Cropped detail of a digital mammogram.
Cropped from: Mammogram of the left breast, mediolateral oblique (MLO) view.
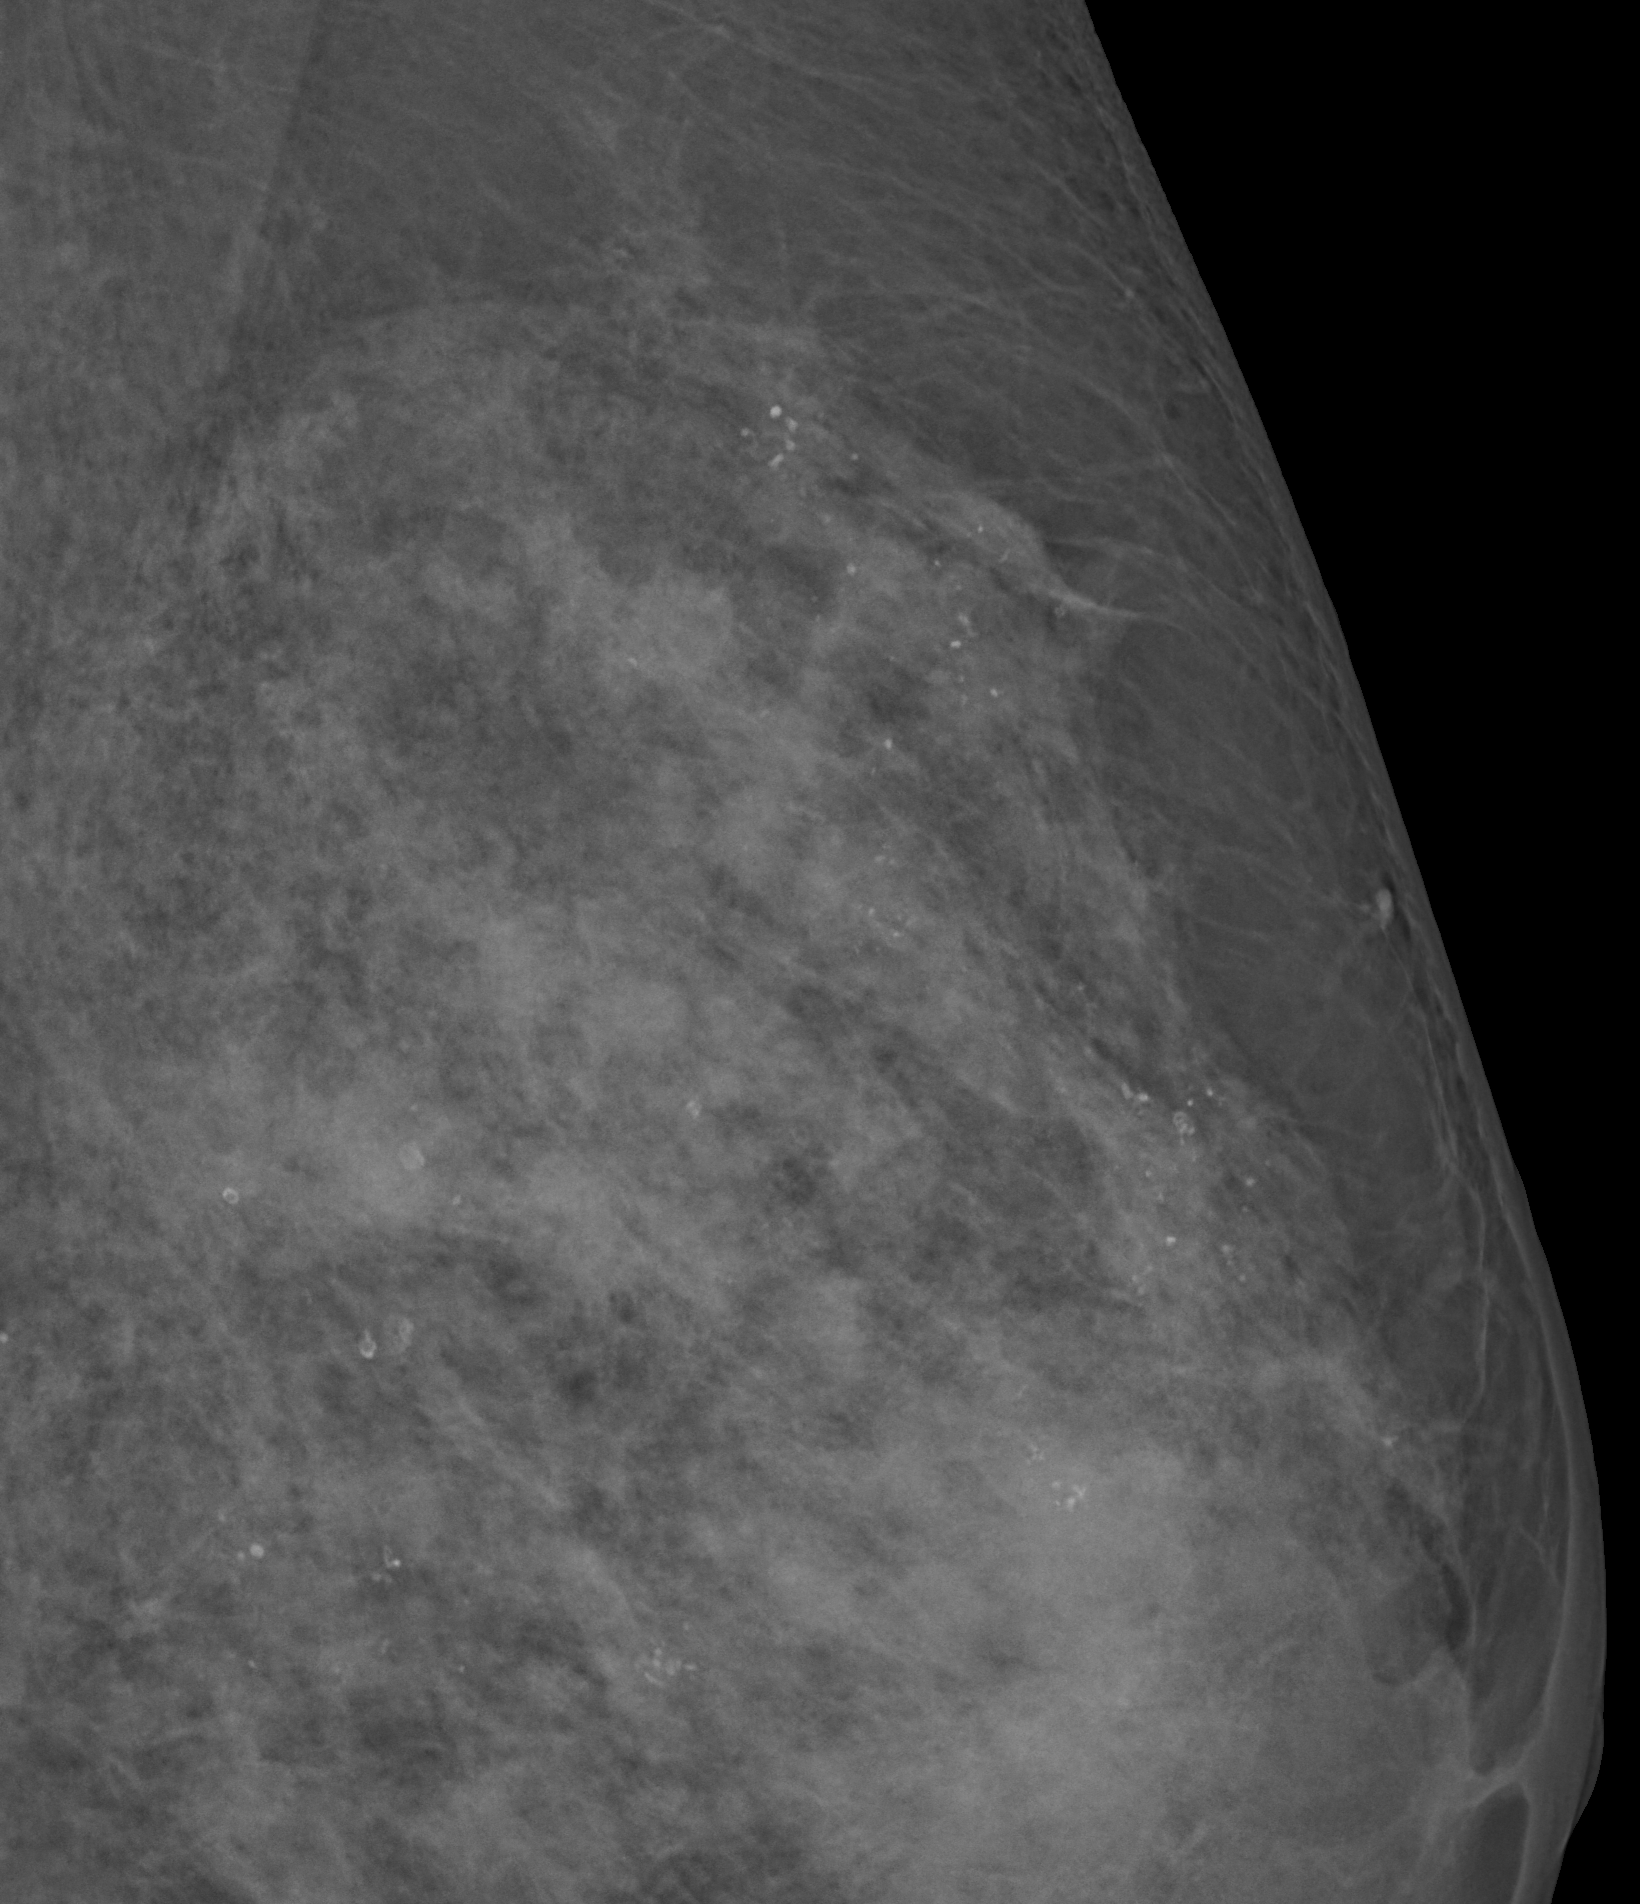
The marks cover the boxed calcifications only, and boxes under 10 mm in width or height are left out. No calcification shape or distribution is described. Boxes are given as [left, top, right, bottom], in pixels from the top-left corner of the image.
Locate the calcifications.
In the image, one box marks microcalcifications, at [355, 340, 1414, 1687].